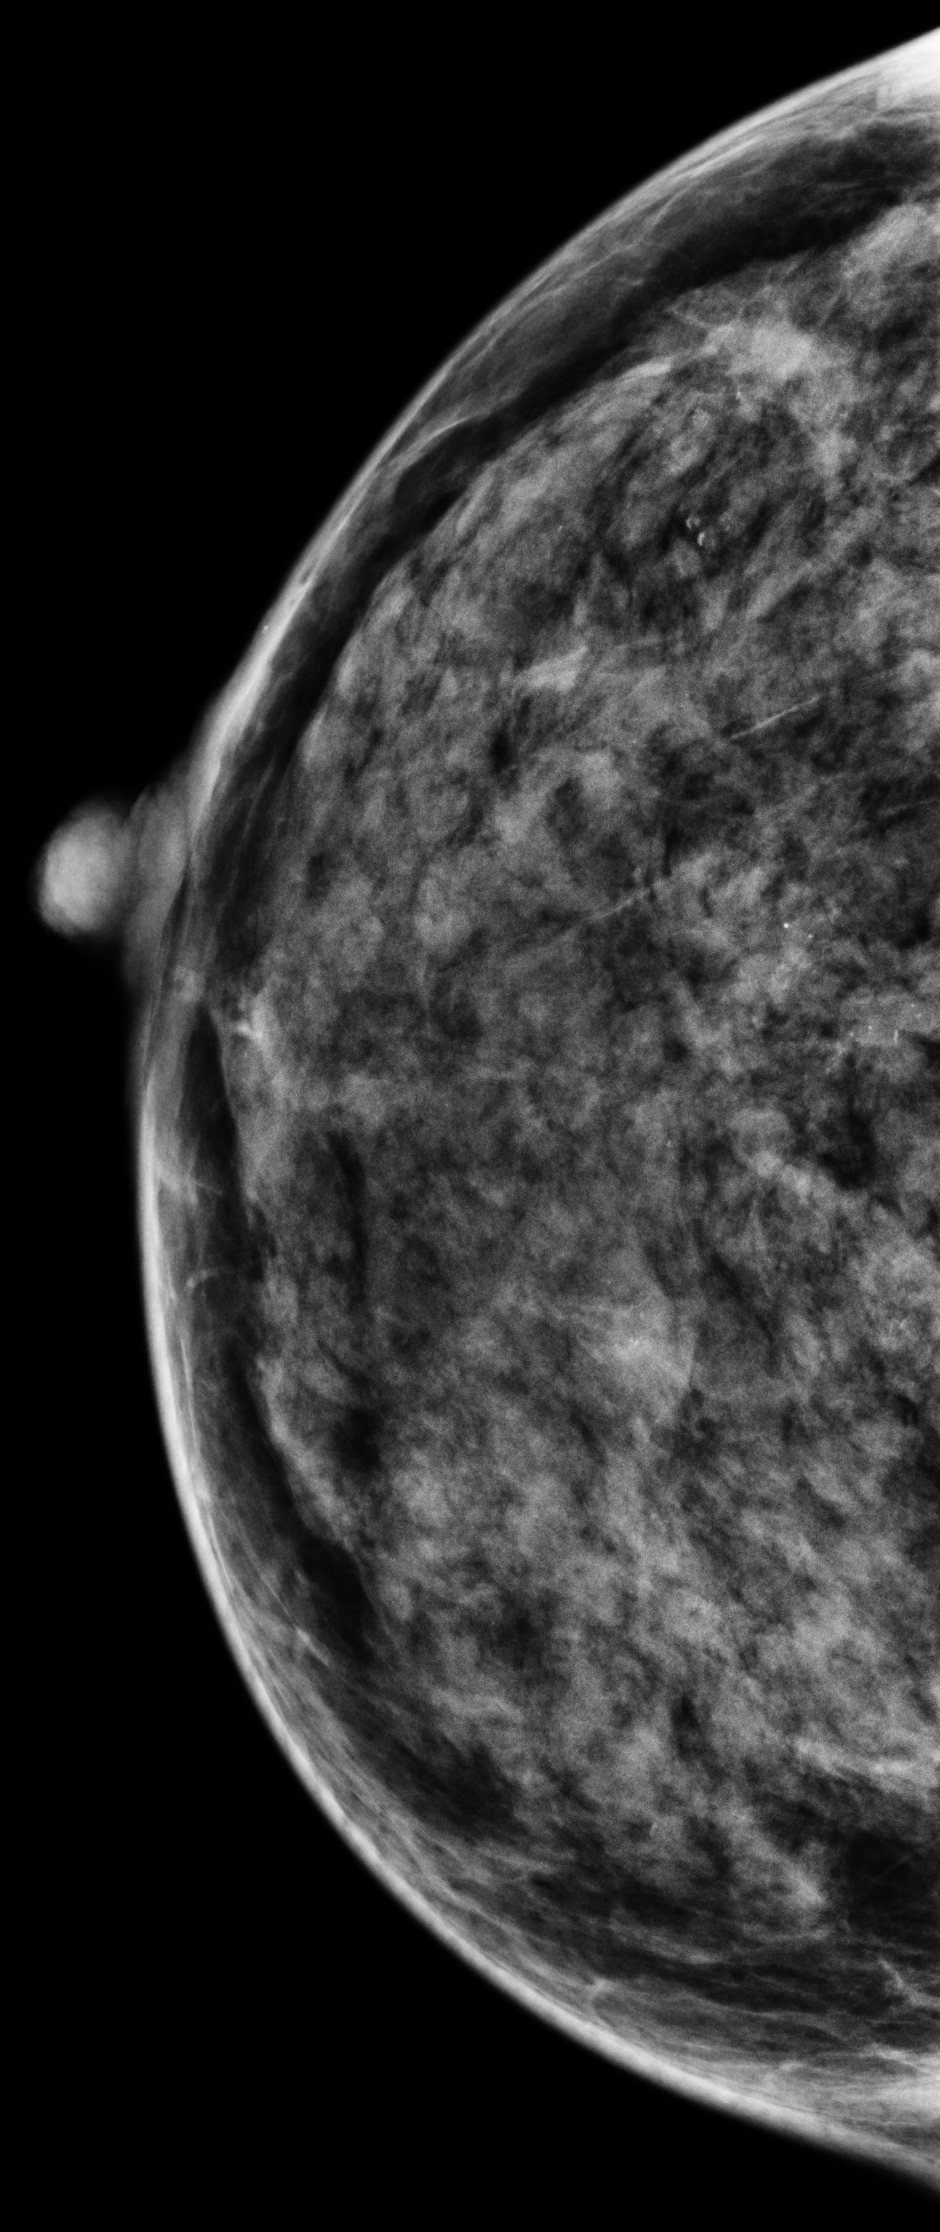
Mammogram of the right breast, CC view.
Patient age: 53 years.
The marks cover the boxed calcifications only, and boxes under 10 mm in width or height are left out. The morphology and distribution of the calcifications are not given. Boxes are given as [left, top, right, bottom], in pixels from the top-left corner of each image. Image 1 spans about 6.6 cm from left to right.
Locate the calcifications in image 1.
In image 1, two boxes mark microcalcifications, at [495, 1236, 743, 1445] and [642, 283, 923, 645].
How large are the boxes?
The boxes measure about 17 x 15 mm and 20 x 25 mm (width x height).
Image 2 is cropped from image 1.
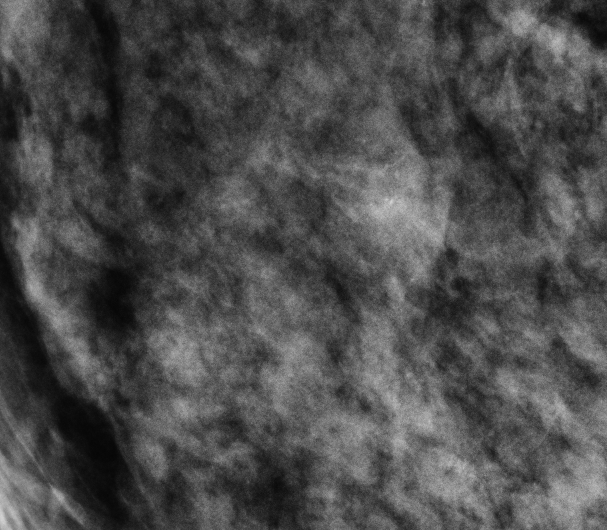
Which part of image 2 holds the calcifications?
The marked calcifications lie within [250, 95, 498, 304] in image 2.
Image 2 contains the first of the boxes listed for image 1.
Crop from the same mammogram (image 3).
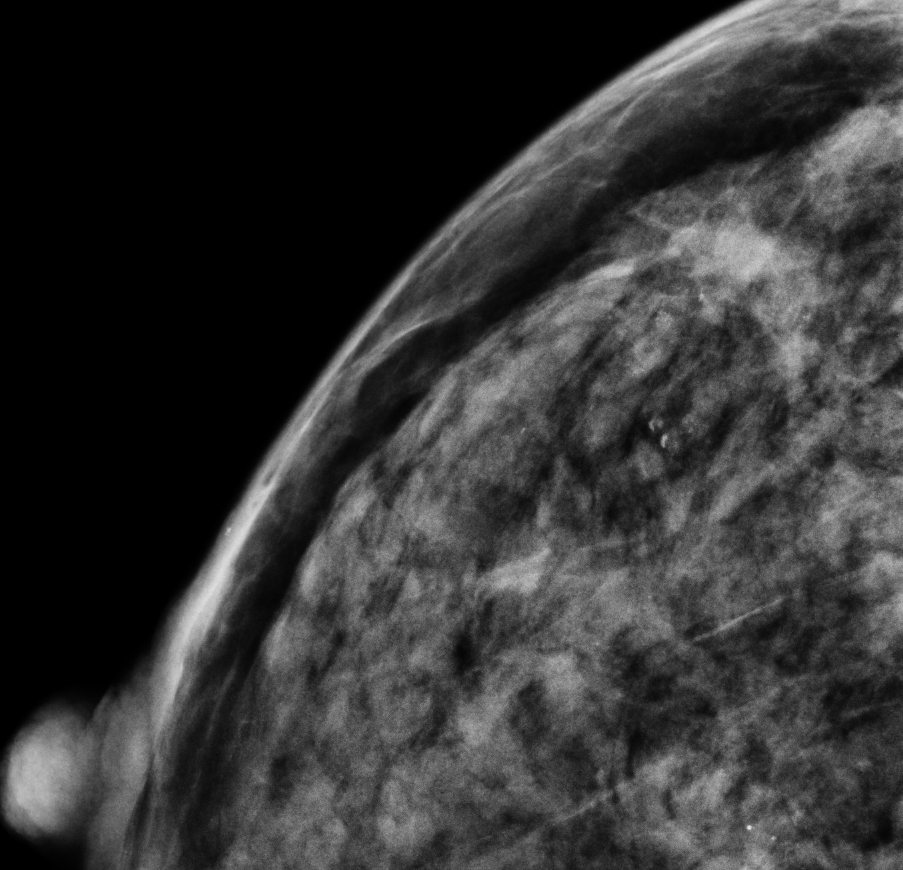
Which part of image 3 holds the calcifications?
The radiologists marked microcalcifications in image 3: [605, 185, 886, 547].
Image 3 contains the second of the boxes listed for image 1.